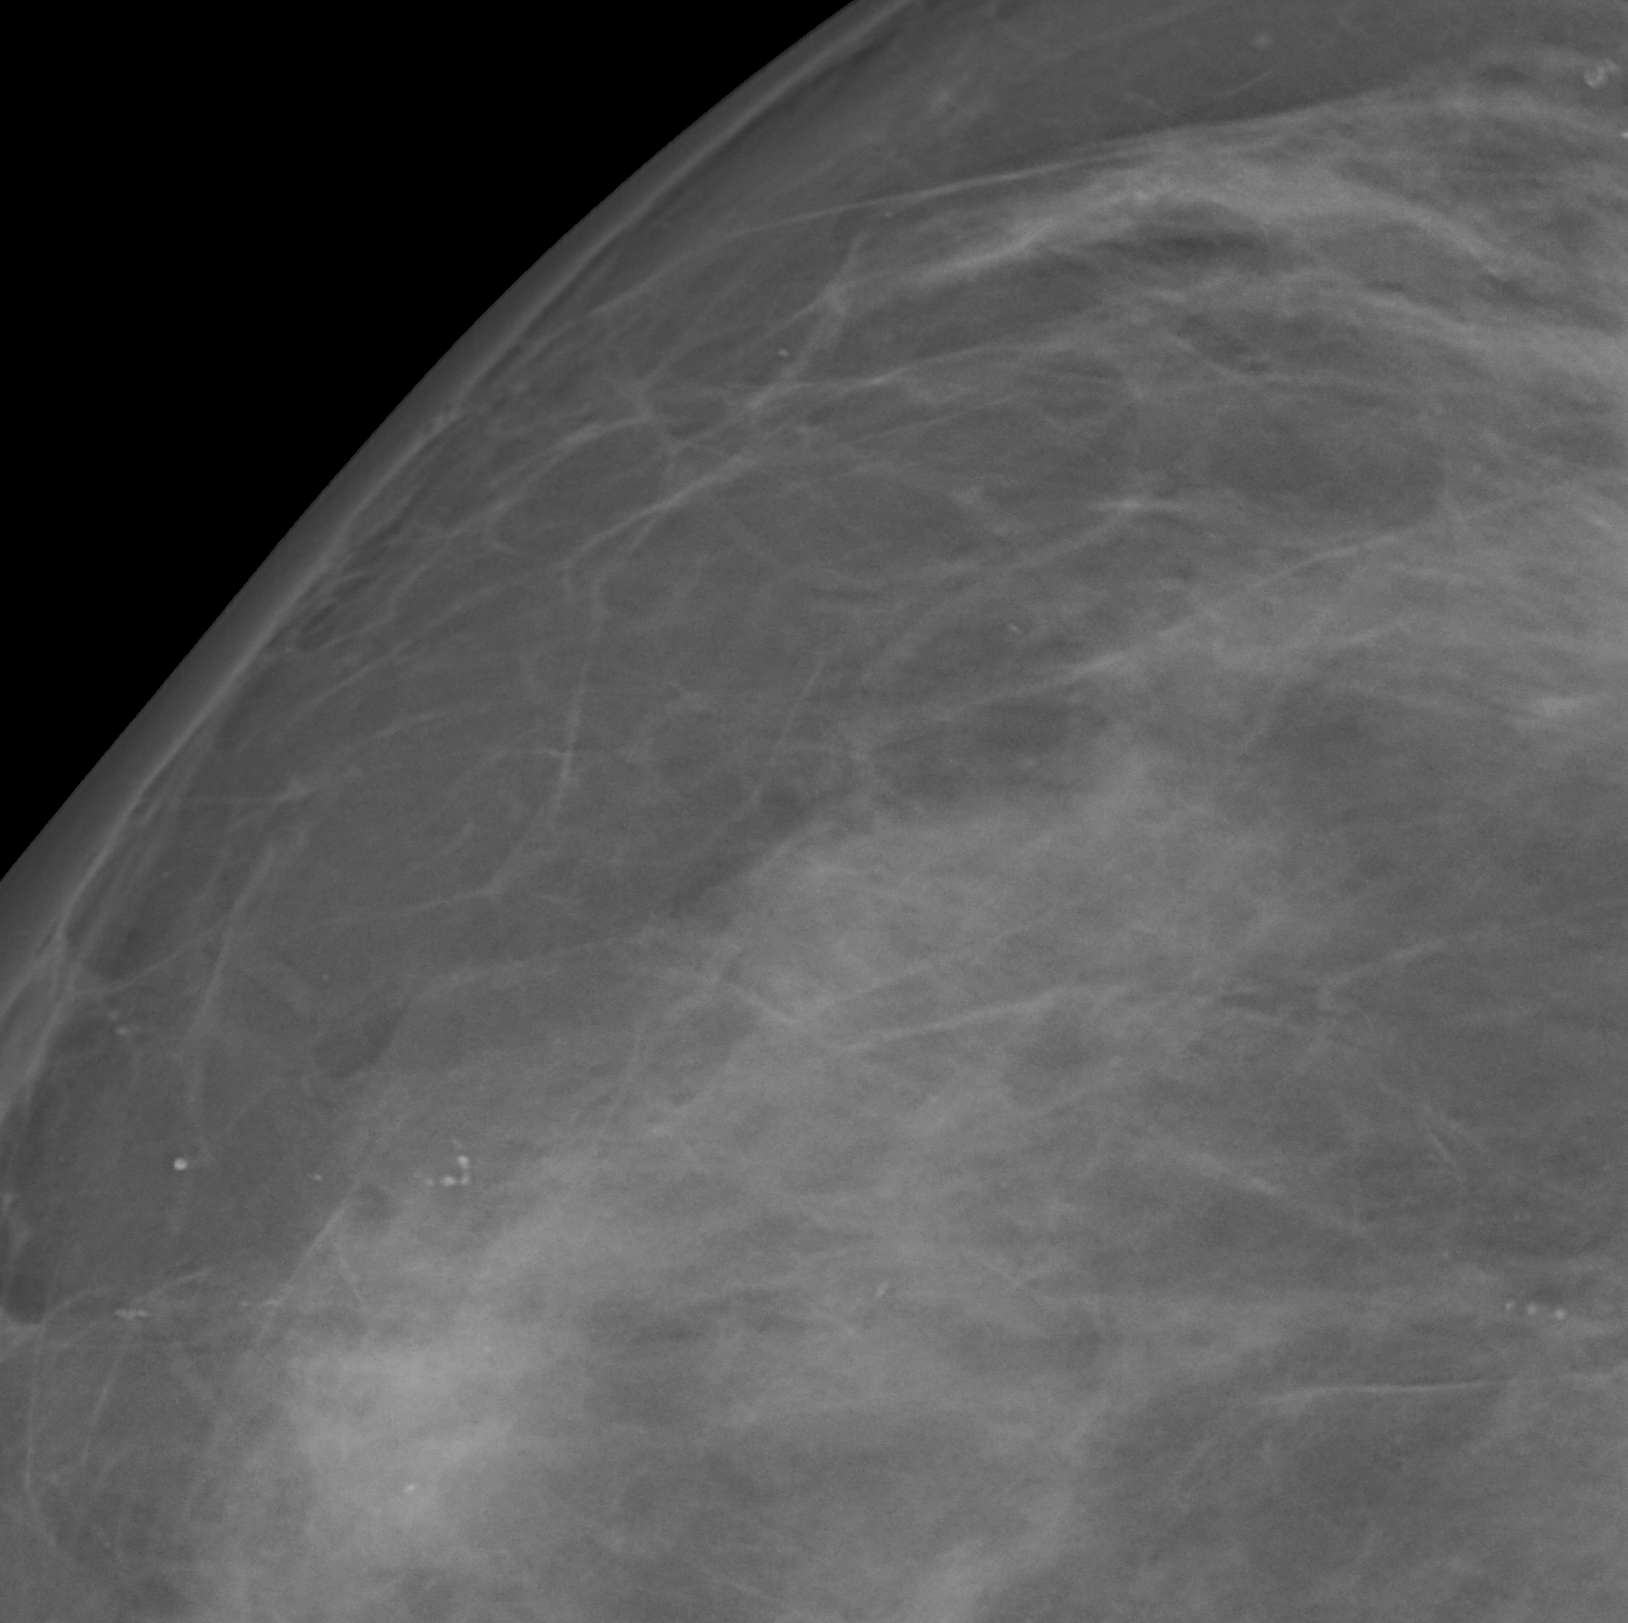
Close-up crop from a mammogram.
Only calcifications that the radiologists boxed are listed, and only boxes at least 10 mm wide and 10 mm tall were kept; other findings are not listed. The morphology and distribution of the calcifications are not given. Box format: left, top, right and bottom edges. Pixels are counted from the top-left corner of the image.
Marked: calcifications, at (left=1395, top=1113, right=1628, bottom=1492).